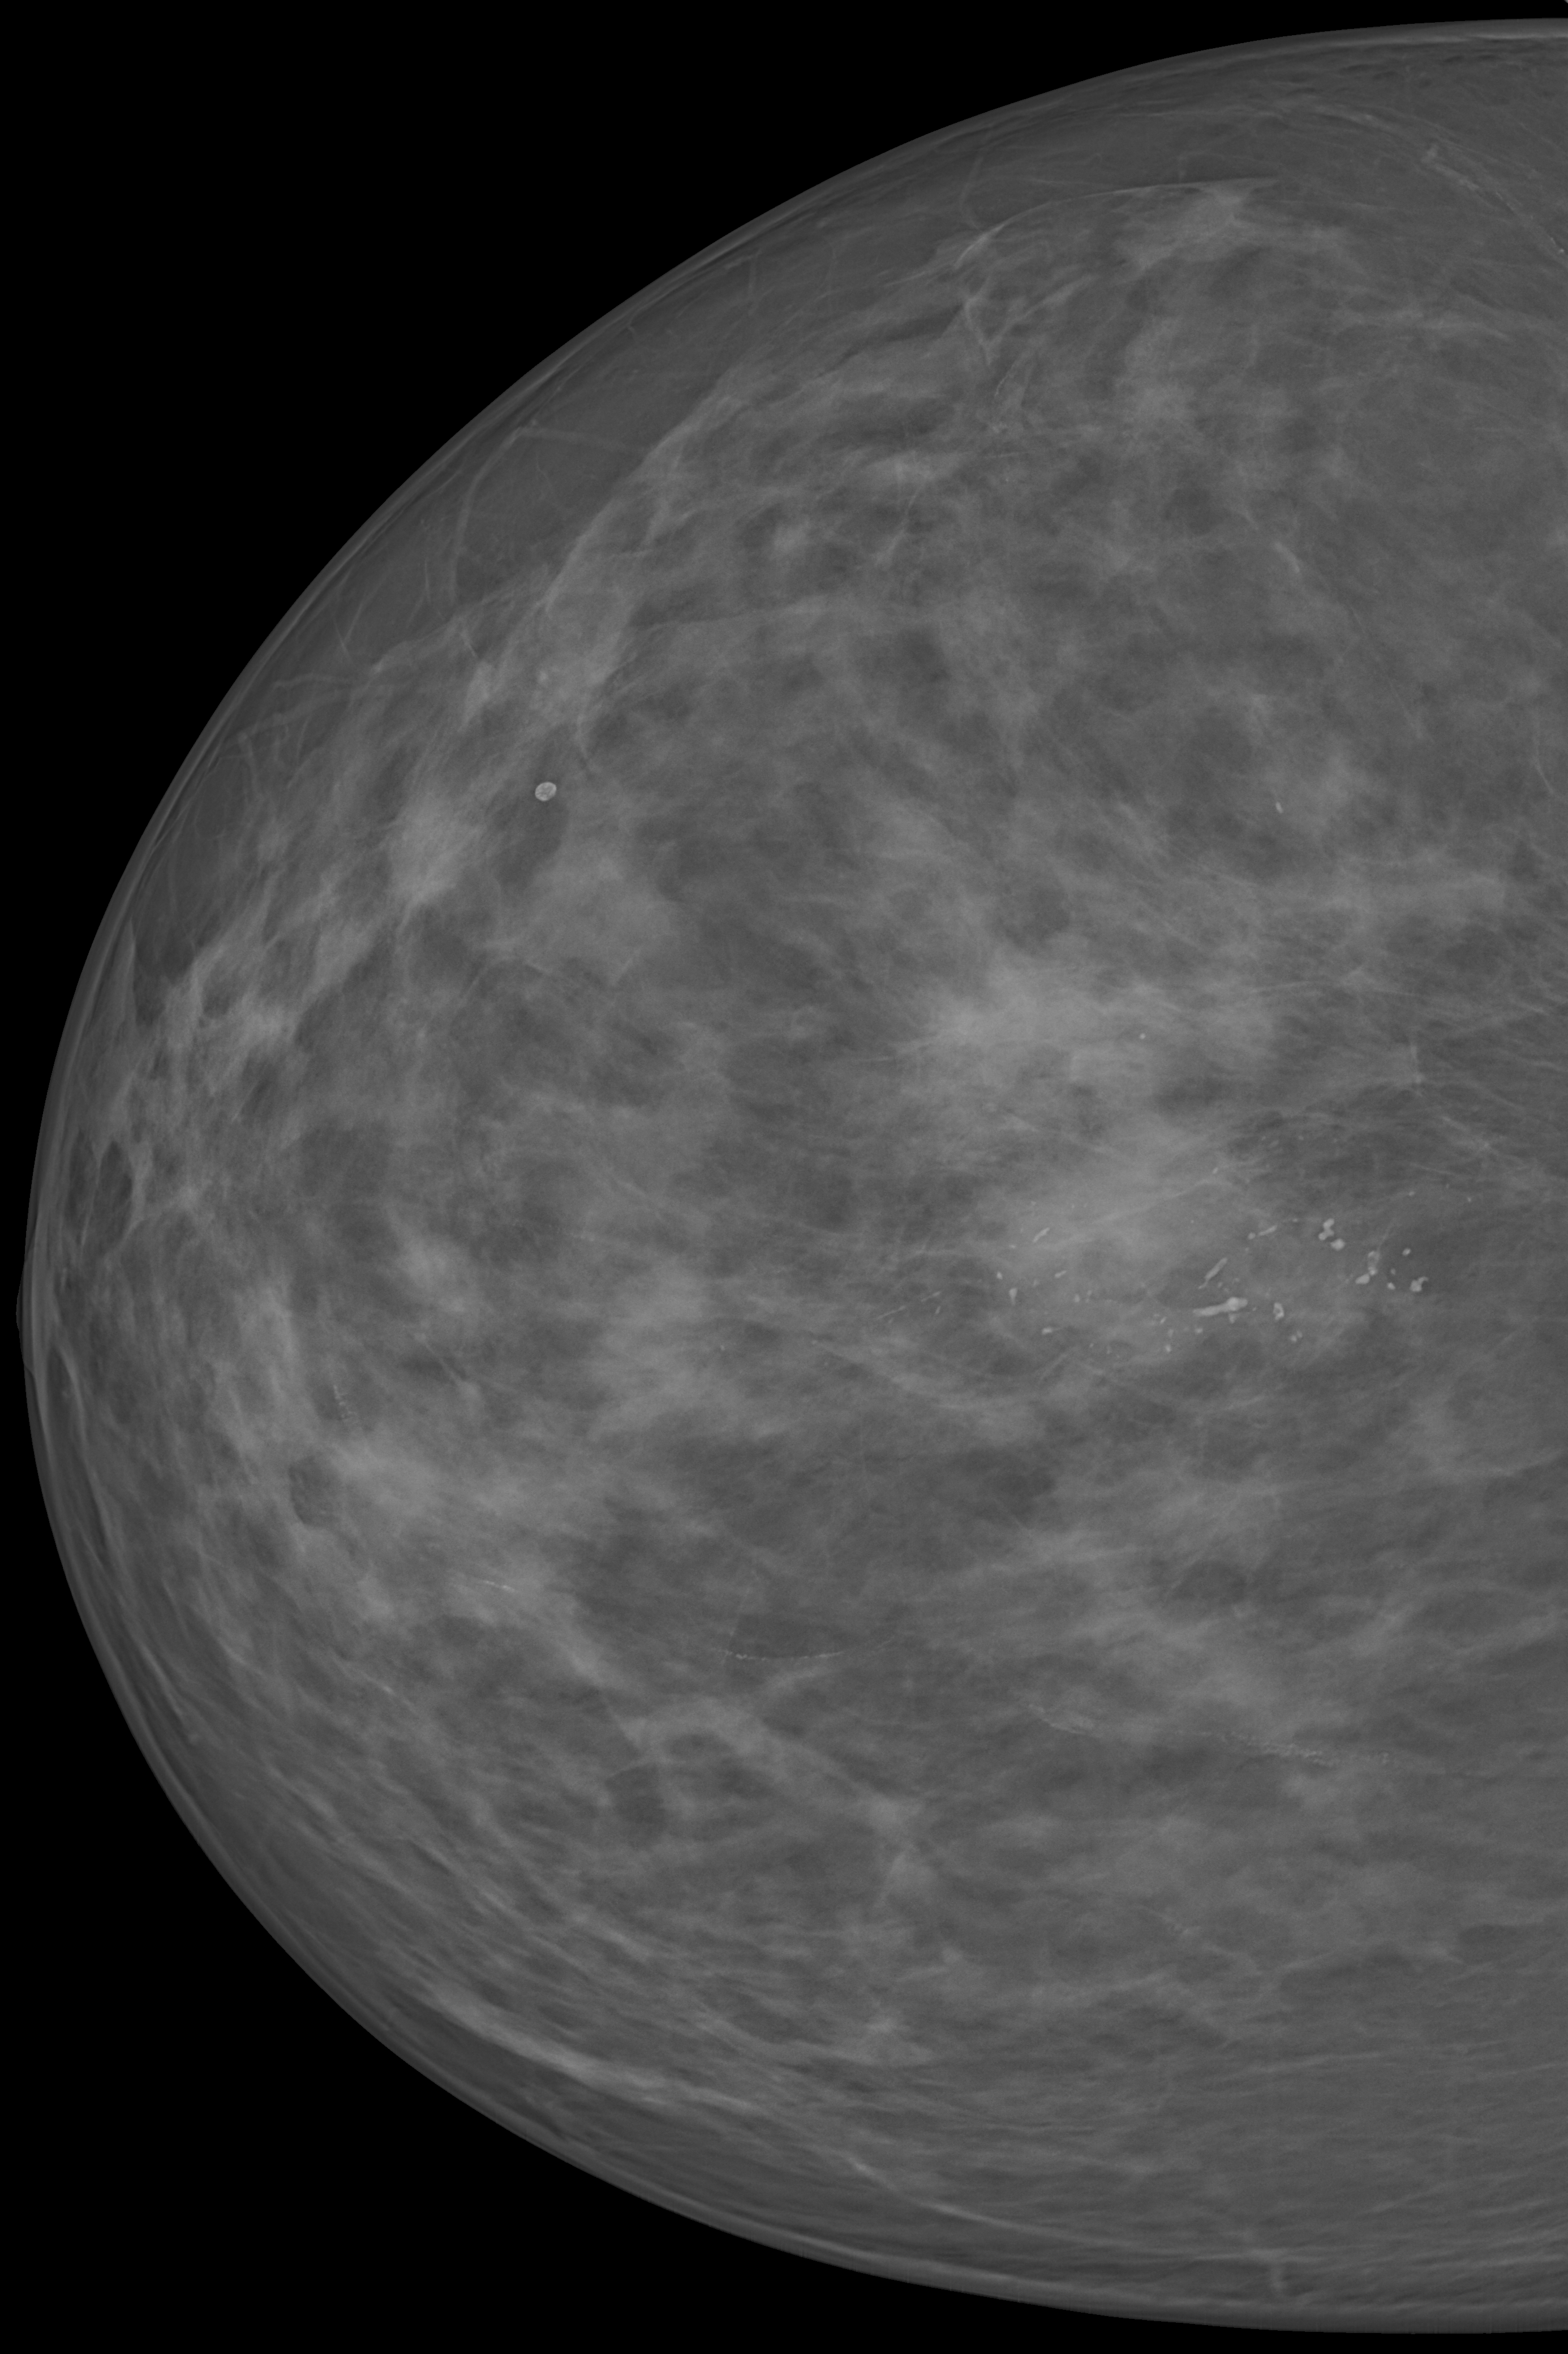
Digital mammography, right breast, craniocaudal (CC) projection.
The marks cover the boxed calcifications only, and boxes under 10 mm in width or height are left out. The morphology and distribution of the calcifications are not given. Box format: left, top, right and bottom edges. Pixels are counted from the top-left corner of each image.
Marked in image 1: microcalcifications, at {"left": 856, "top": 1133, "right": 1470, "bottom": 1419}.
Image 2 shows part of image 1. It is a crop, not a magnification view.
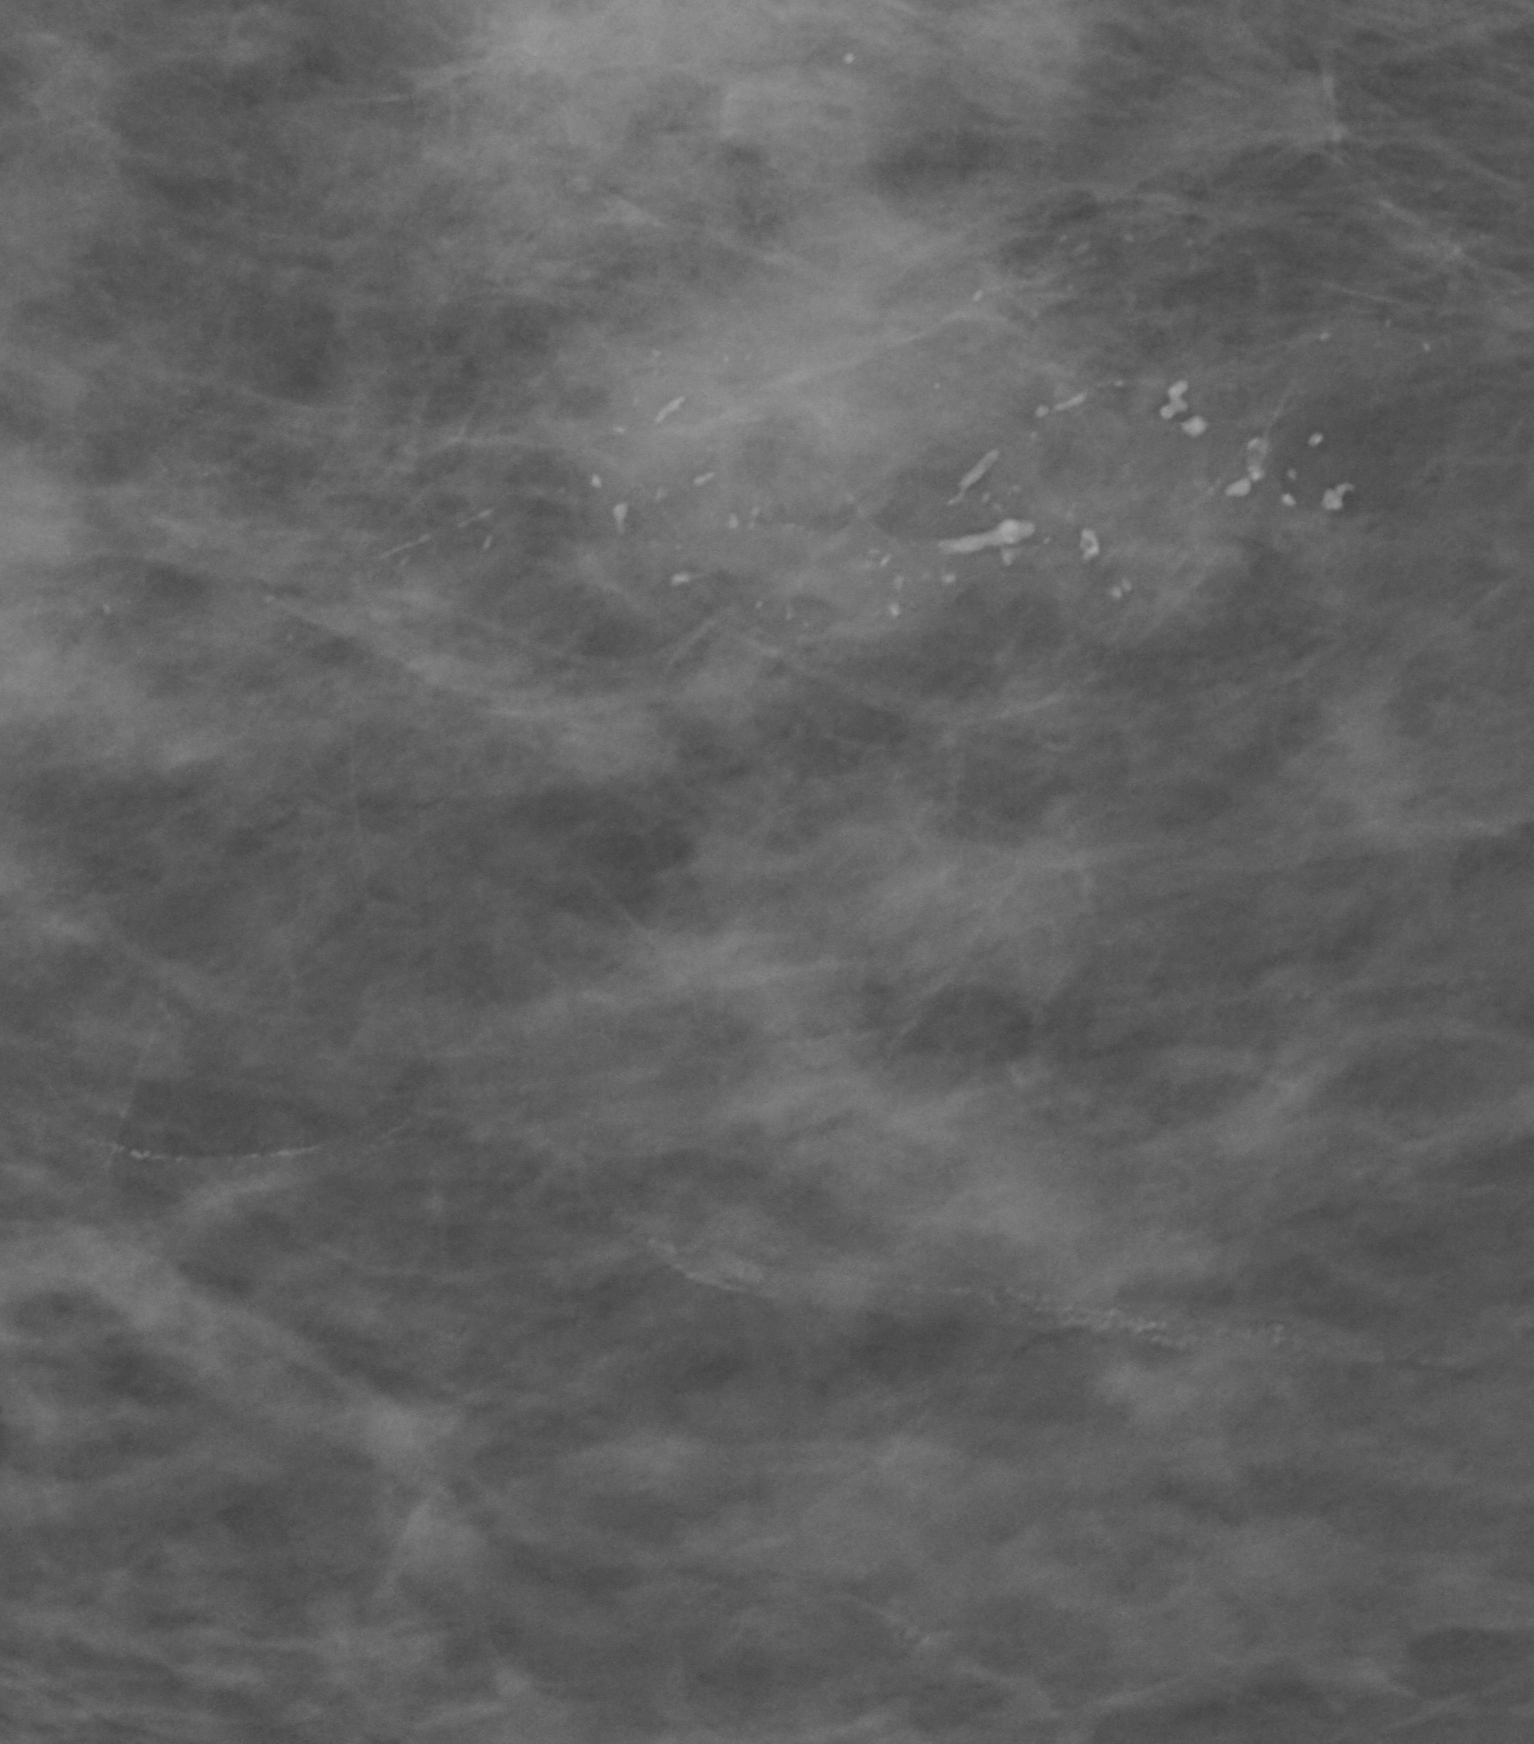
In image 2, the box around the marked calcifications lies at {"left": 343, "top": 229, "right": 1428, "bottom": 735}.